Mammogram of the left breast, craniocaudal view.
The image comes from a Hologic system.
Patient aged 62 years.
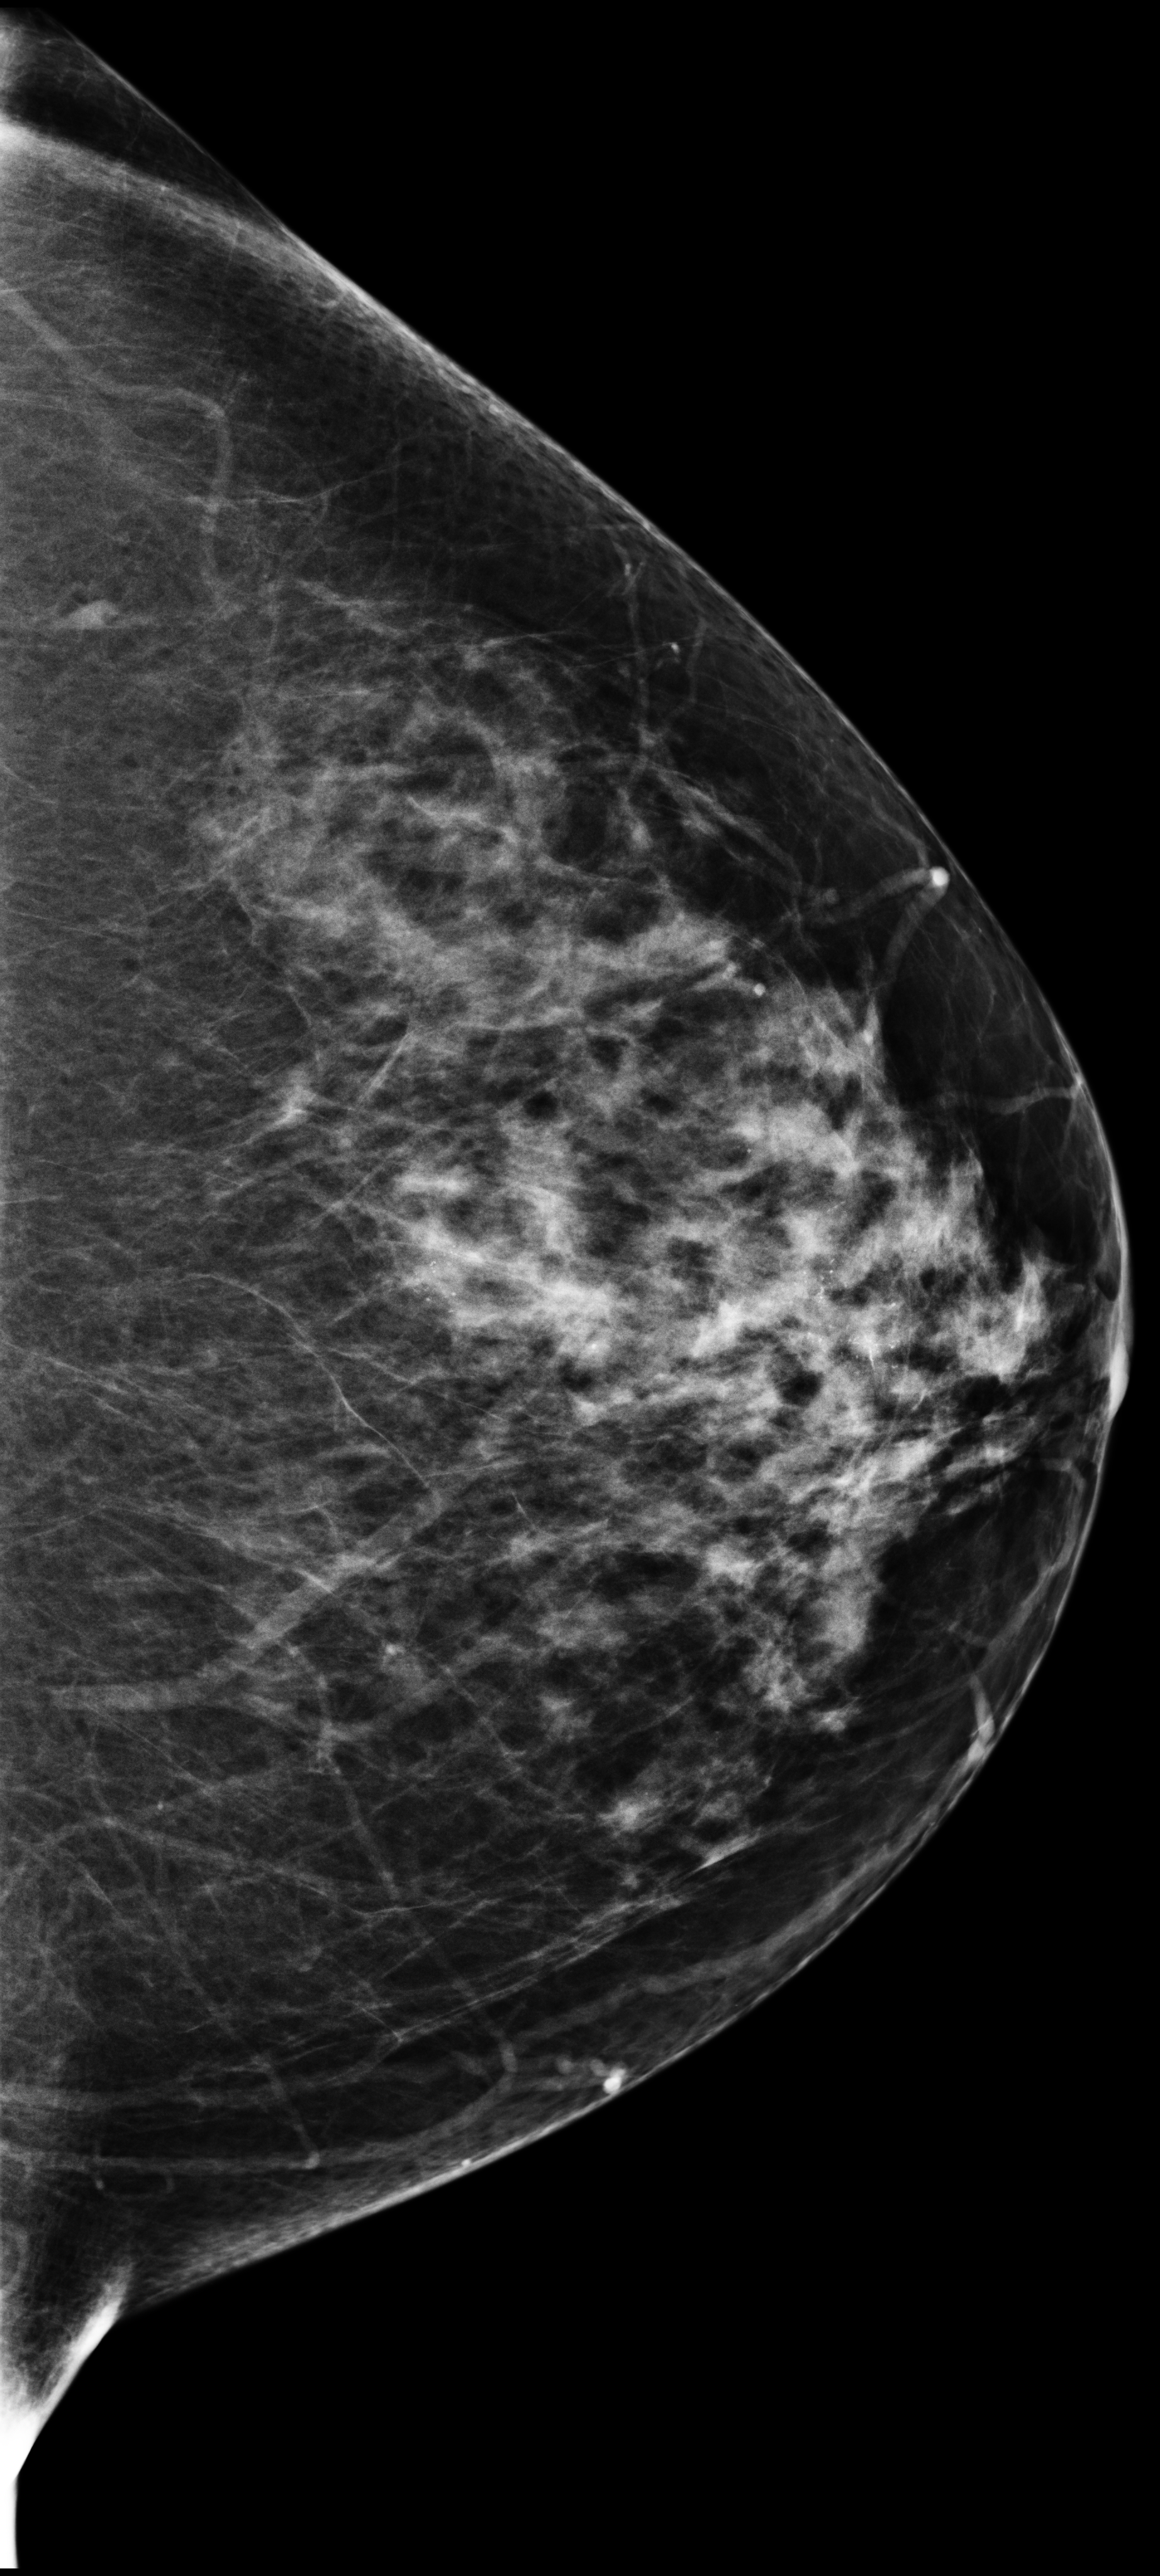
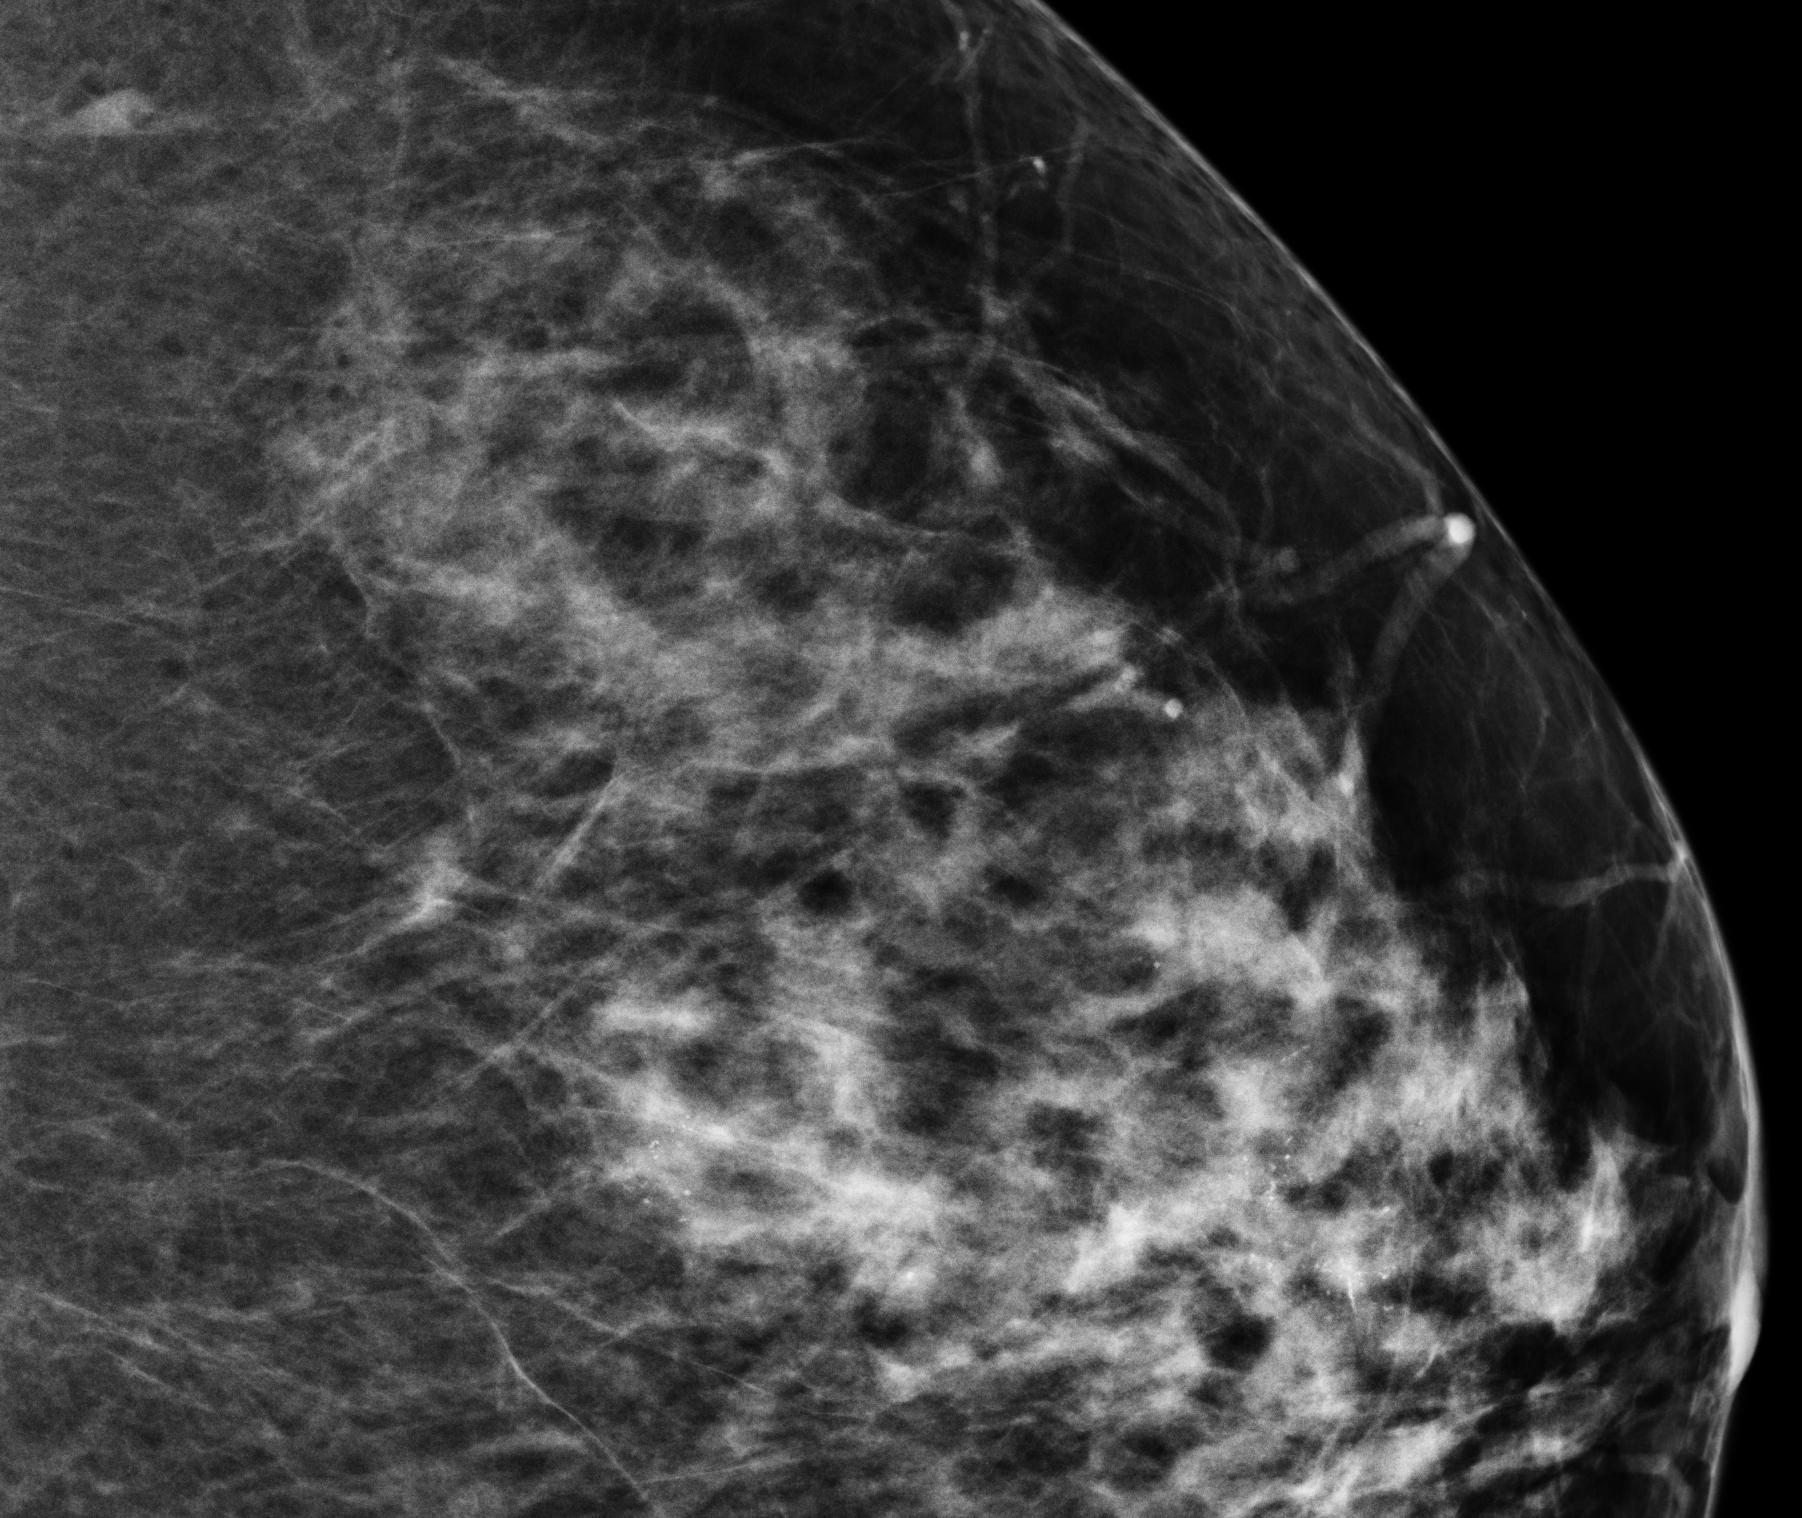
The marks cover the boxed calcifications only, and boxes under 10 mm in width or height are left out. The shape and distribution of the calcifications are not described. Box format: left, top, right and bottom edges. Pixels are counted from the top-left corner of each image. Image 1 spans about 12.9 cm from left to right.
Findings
Calcifications are marked in image 1 (one box): (left=390, top=1184, right=1020, bottom=1452).
The box measures about 70 x 30 mm (width x height).
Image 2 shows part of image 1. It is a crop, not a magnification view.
The marked calcifications lie within (left=586, top=1018, right=1587, bottom=1444) in image 2.